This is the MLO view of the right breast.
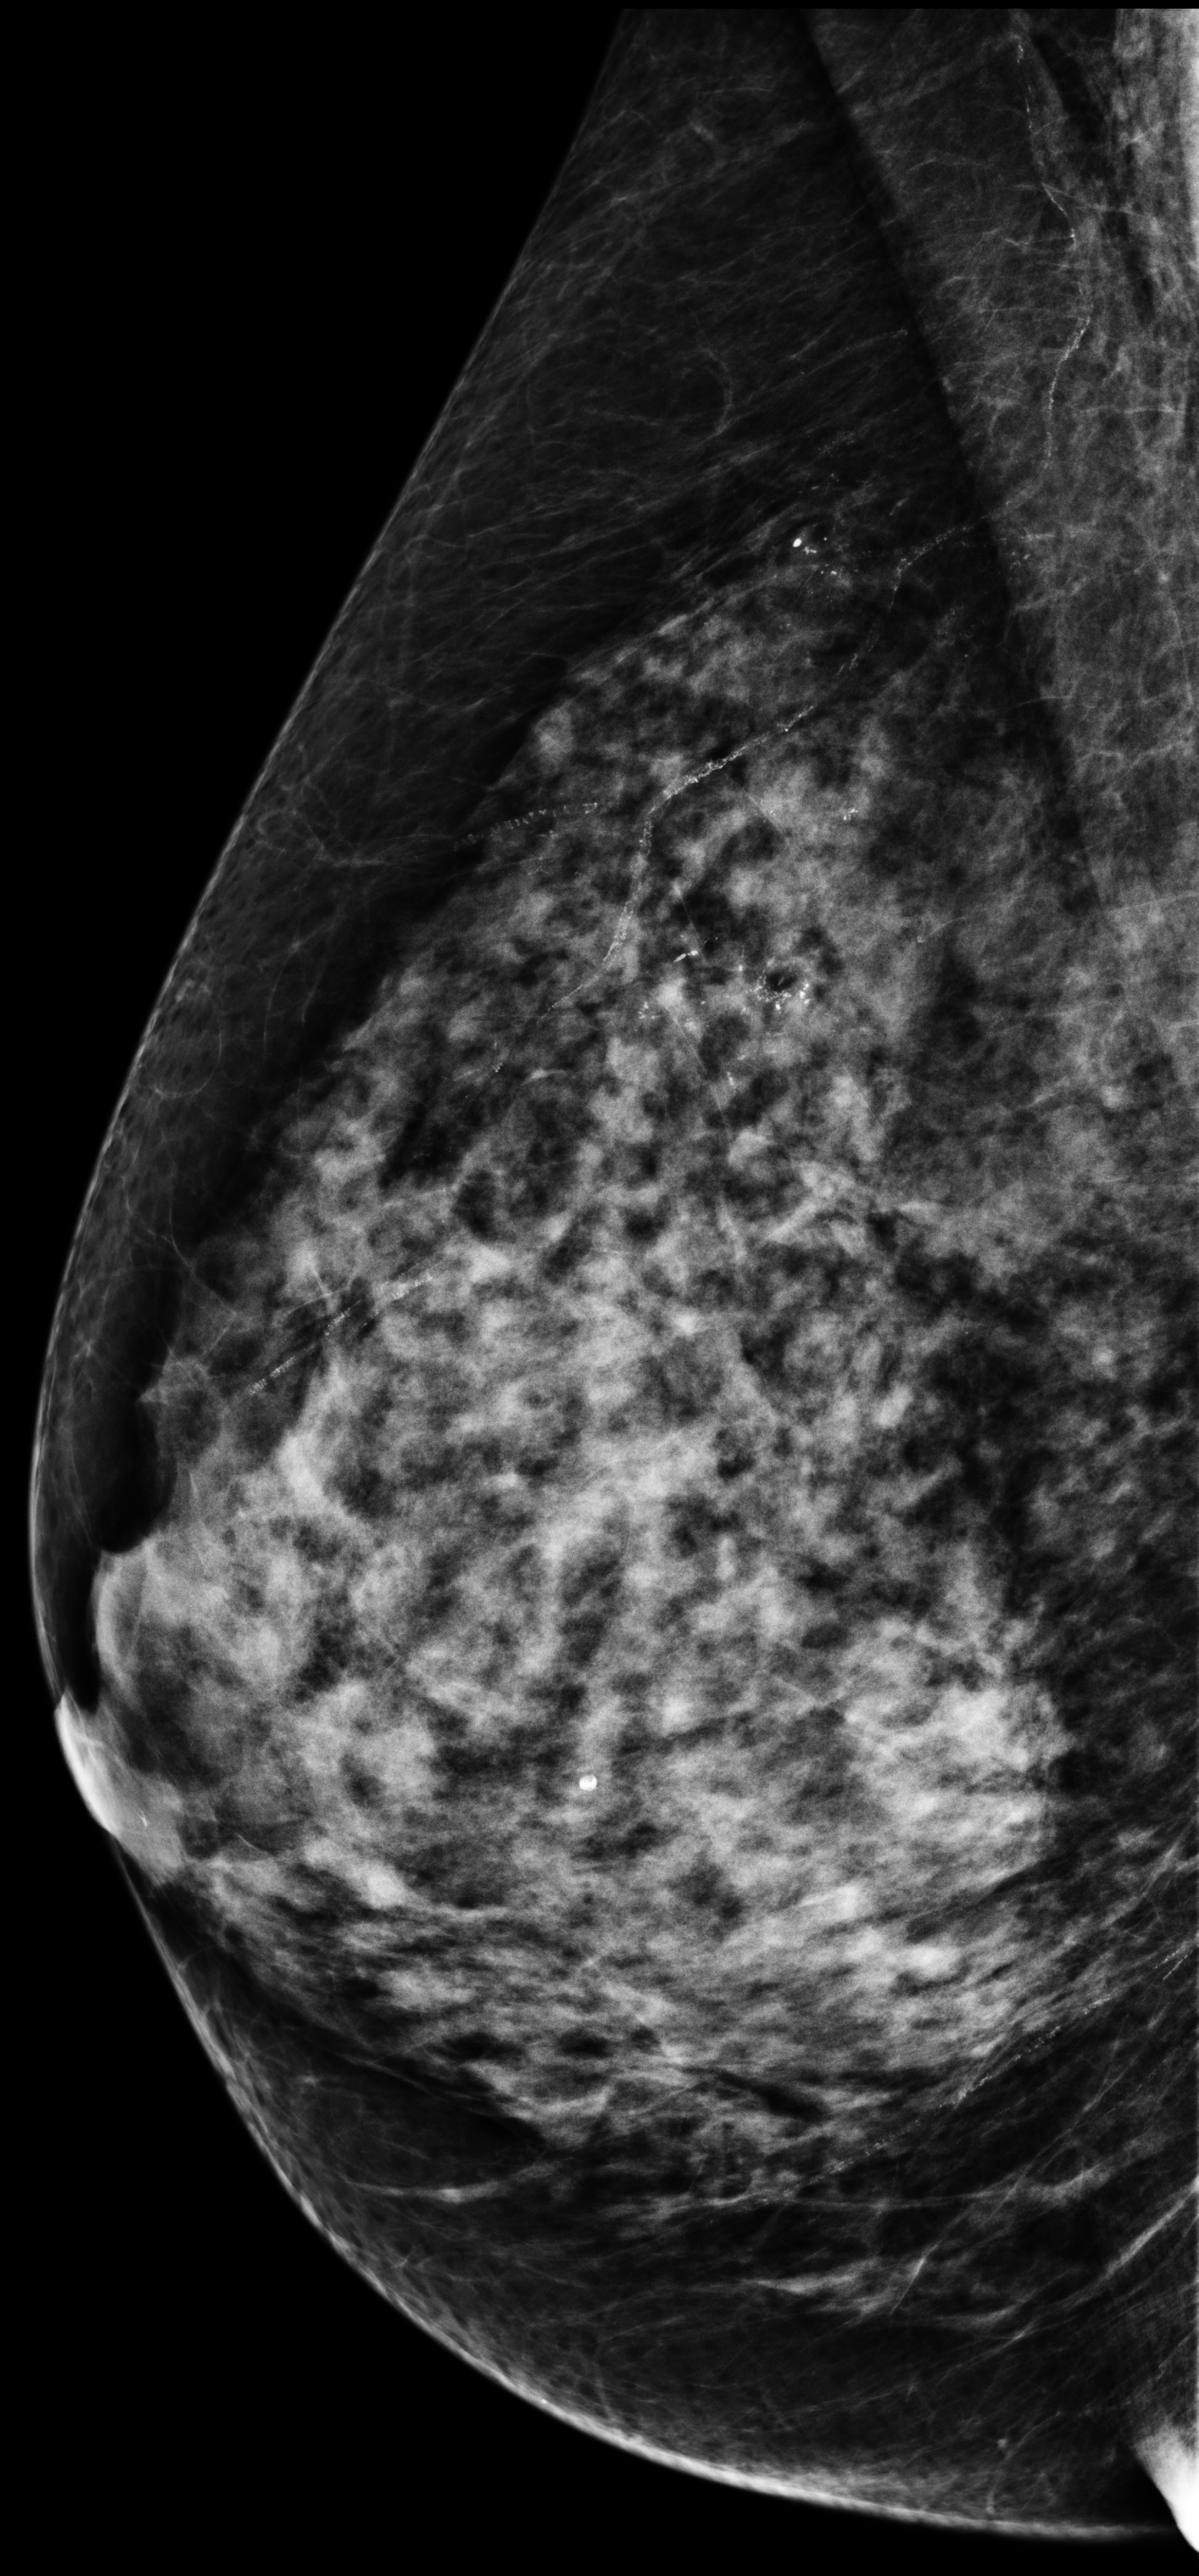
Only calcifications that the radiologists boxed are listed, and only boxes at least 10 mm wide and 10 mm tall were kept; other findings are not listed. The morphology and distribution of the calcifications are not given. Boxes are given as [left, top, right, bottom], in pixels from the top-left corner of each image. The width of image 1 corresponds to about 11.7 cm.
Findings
In image 1, two boxes mark calcifications, at [616, 934, 861, 1087] and [745, 490, 915, 640].
Size of the boxes: about 24 x 15 mm and 17 x 15 mm (width x height).
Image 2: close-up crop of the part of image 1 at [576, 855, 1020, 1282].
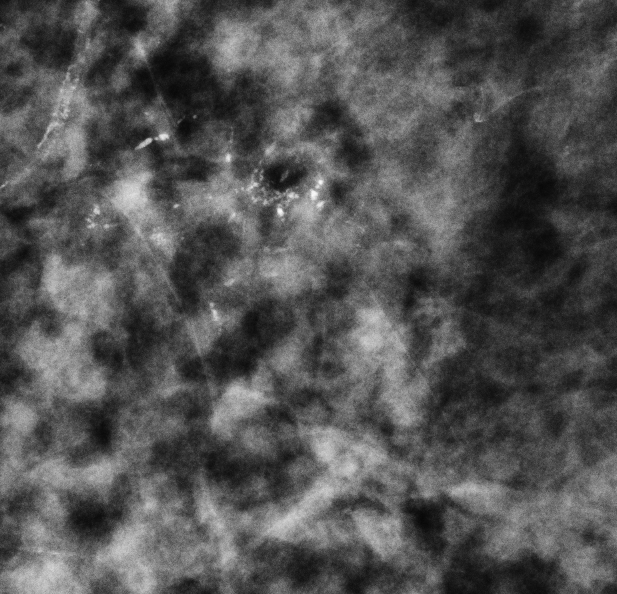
In image 2, the box around the marked calcifications lies at [55, 110, 396, 324].
Image 2 contains the first of the boxes listed for image 1.
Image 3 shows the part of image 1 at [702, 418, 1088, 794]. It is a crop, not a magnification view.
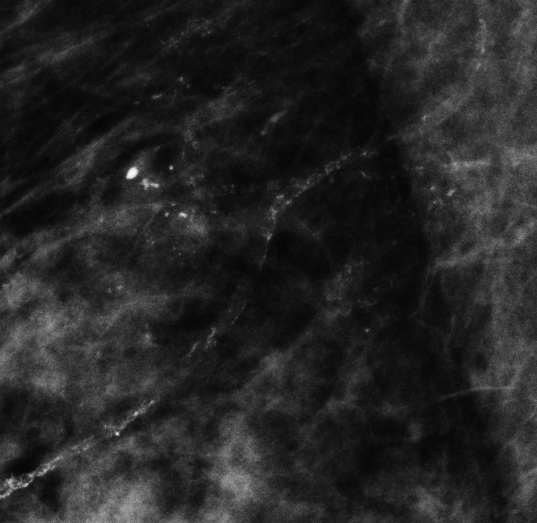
The marked calcifications lie within [59, 100, 296, 308] in image 3.
Image 3 contains the second of the boxes listed for image 1.